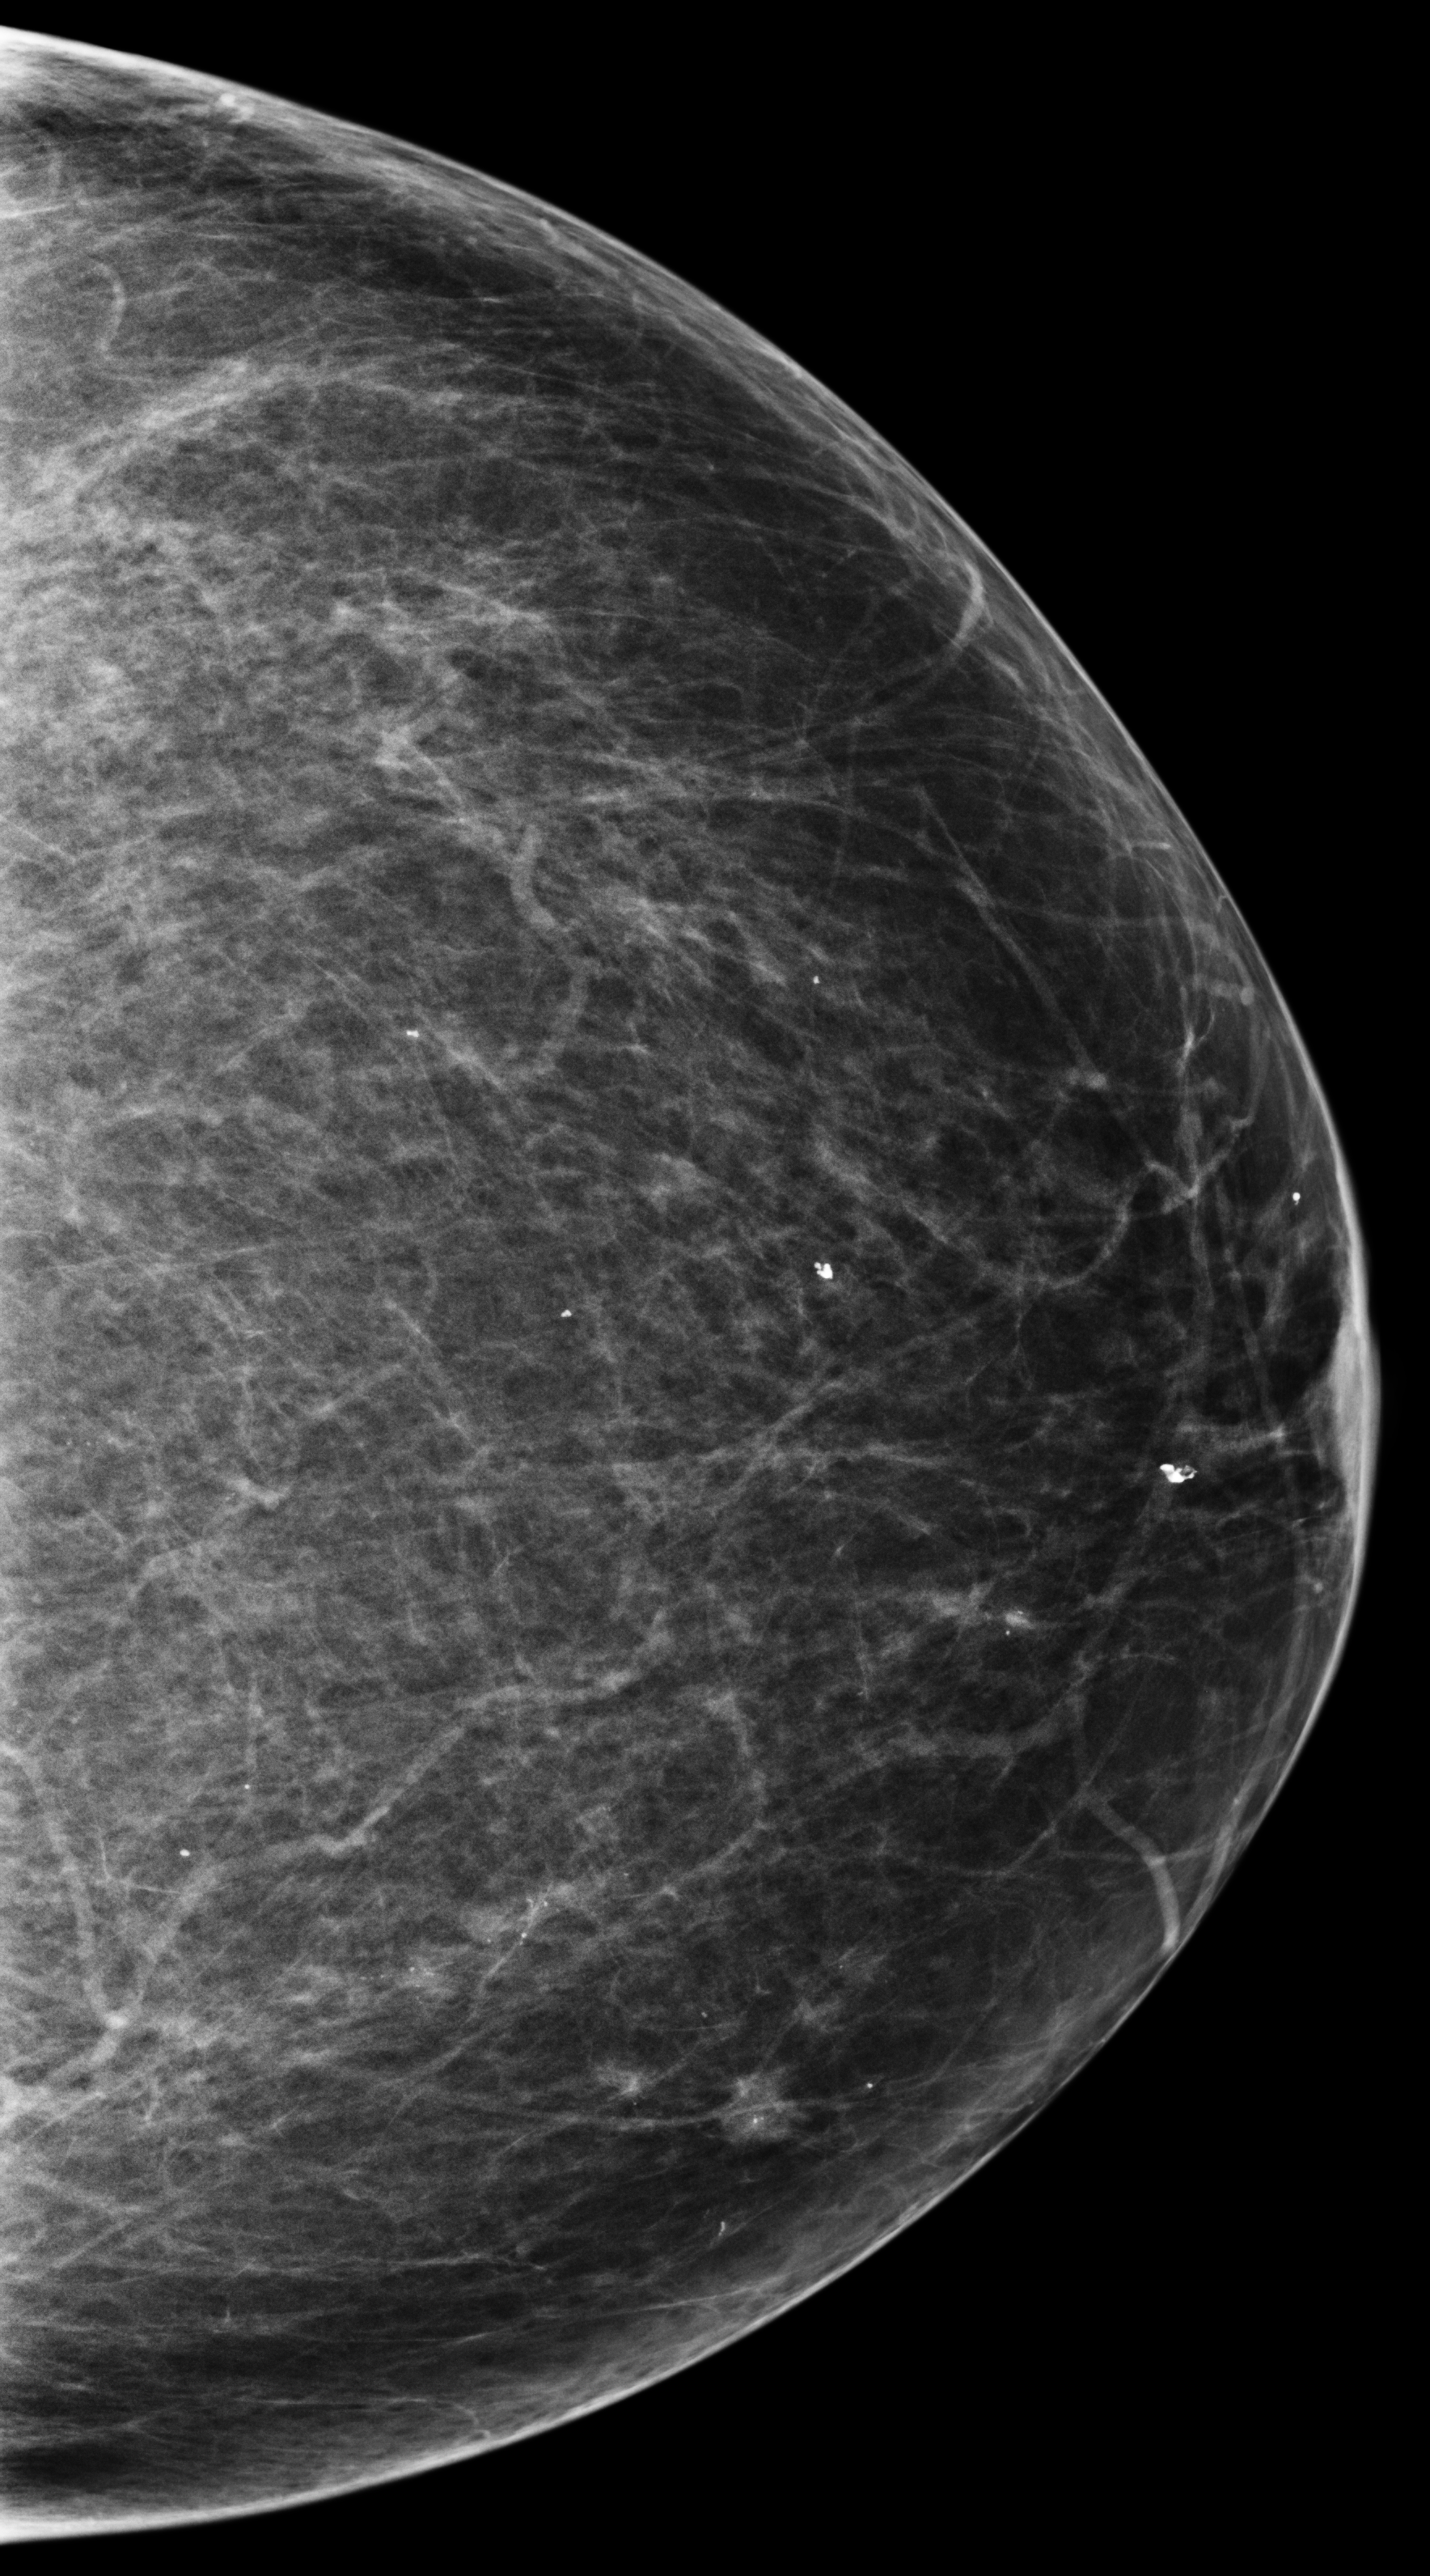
Mammogram of the left breast, craniocaudal view.
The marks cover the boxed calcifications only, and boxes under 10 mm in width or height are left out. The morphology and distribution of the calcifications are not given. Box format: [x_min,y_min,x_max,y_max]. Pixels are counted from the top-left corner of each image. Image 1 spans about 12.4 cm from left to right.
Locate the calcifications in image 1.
The radiologists marked microcalcifications in image 1: [44,1388,222,1511] and [324,1875,628,1997].
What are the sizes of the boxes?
Size of the boxes: about 15 x 11 mm and 26 x 11 mm (width x height).
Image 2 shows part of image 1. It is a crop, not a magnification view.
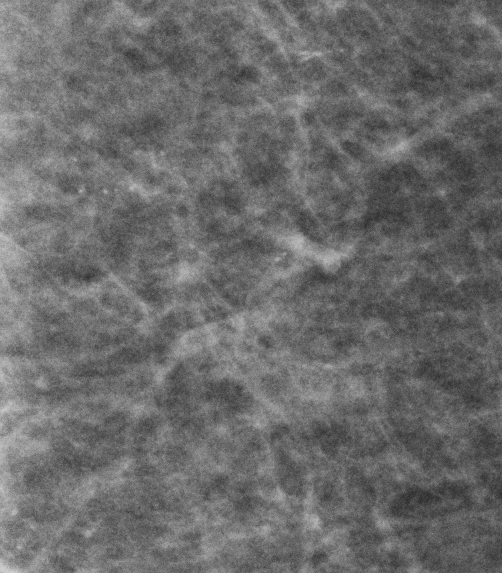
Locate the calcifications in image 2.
Microcalcifications are marked in image 2 (one box): [50,123,271,275].
Image 2 contains the first of the boxes listed for image 1.
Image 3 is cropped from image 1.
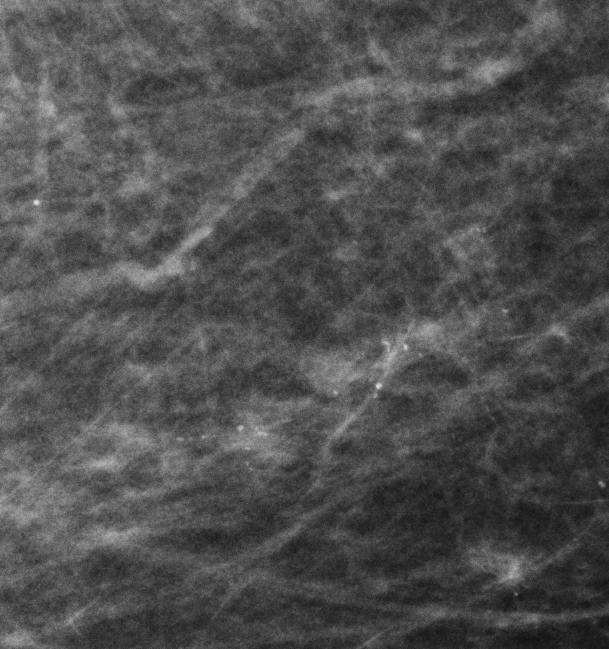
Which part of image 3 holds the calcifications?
In image 3, one box marks microcalcifications, at [132,311,507,462].
Image 3 contains the second of the boxes listed for image 1.